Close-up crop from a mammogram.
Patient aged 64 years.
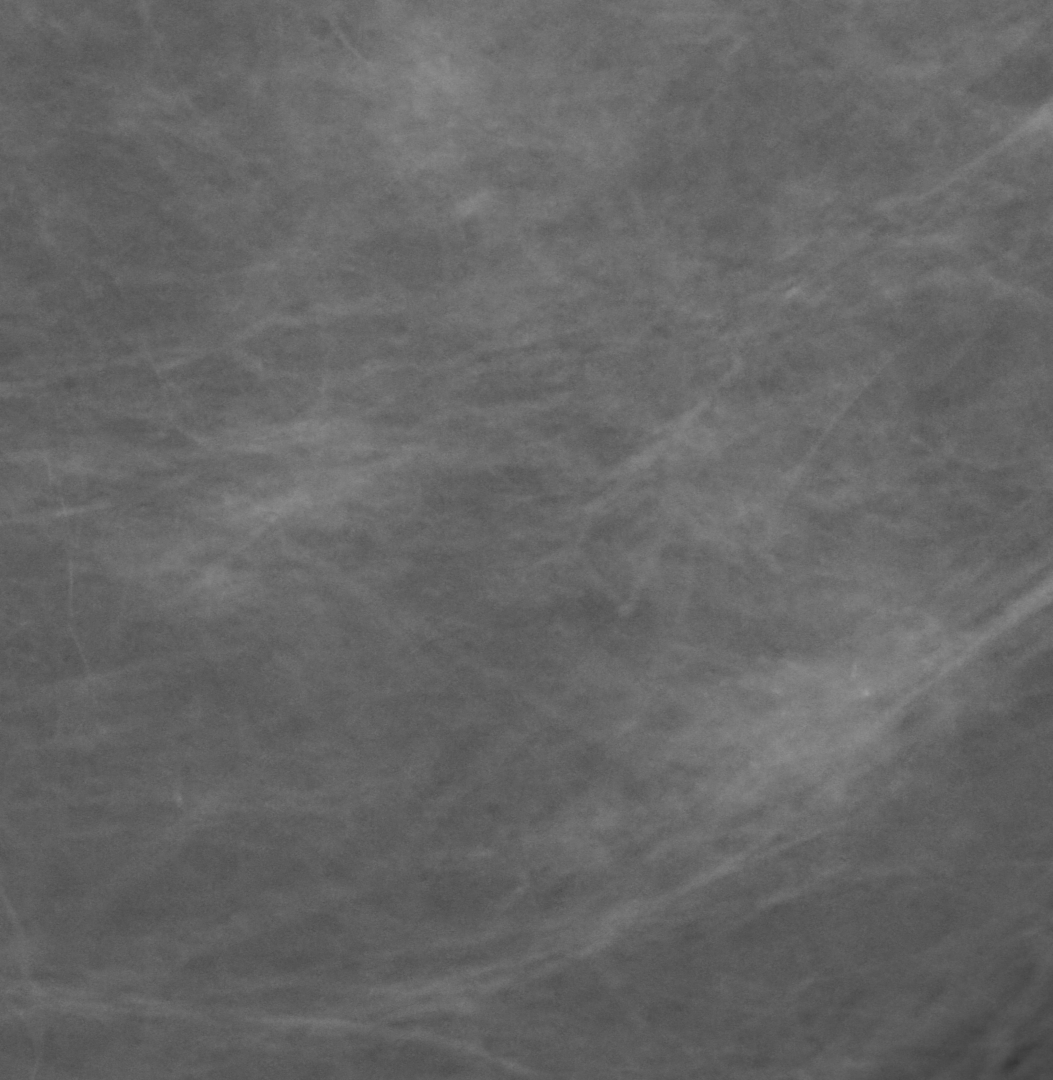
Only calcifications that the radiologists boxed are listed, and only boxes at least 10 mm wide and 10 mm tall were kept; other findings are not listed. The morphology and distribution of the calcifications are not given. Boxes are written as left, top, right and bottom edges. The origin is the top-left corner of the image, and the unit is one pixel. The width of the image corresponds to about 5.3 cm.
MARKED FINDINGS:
Marked: microcalcifications, at (left=629, top=620, right=982, bottom=855).
The box measures about 18 x 12 mm (width x height).